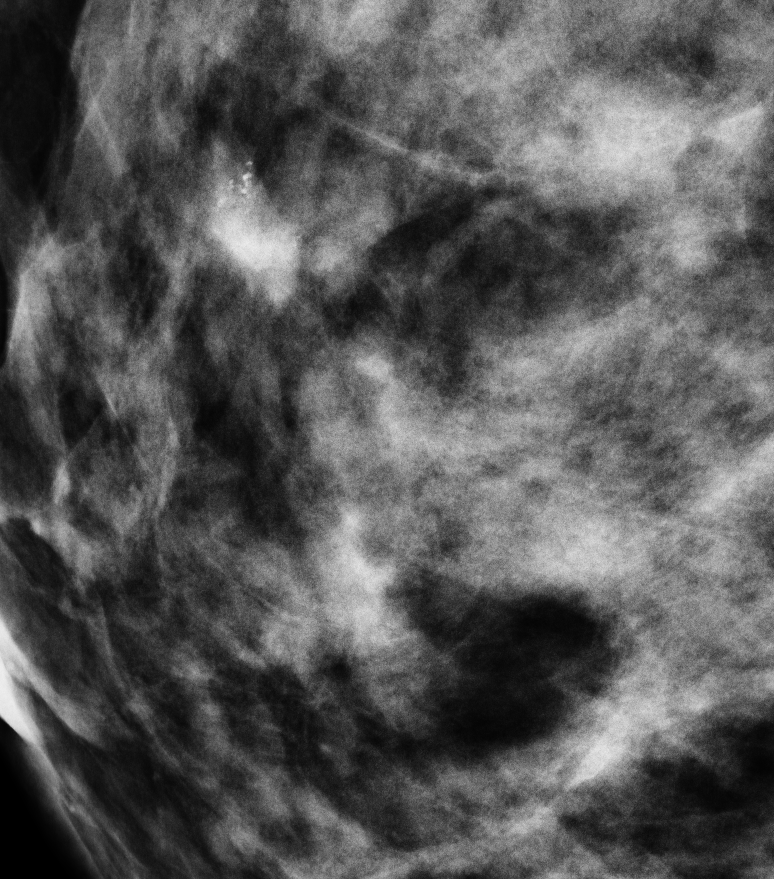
Part of a mammogram, cropped from the full view.
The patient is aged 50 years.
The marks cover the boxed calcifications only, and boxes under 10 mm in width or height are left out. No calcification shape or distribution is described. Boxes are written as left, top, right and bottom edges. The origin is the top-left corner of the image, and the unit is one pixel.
{"finding": "calcifications", "boxes": [{"left": 159, "top": 107, "right": 329, "bottom": 306}]}